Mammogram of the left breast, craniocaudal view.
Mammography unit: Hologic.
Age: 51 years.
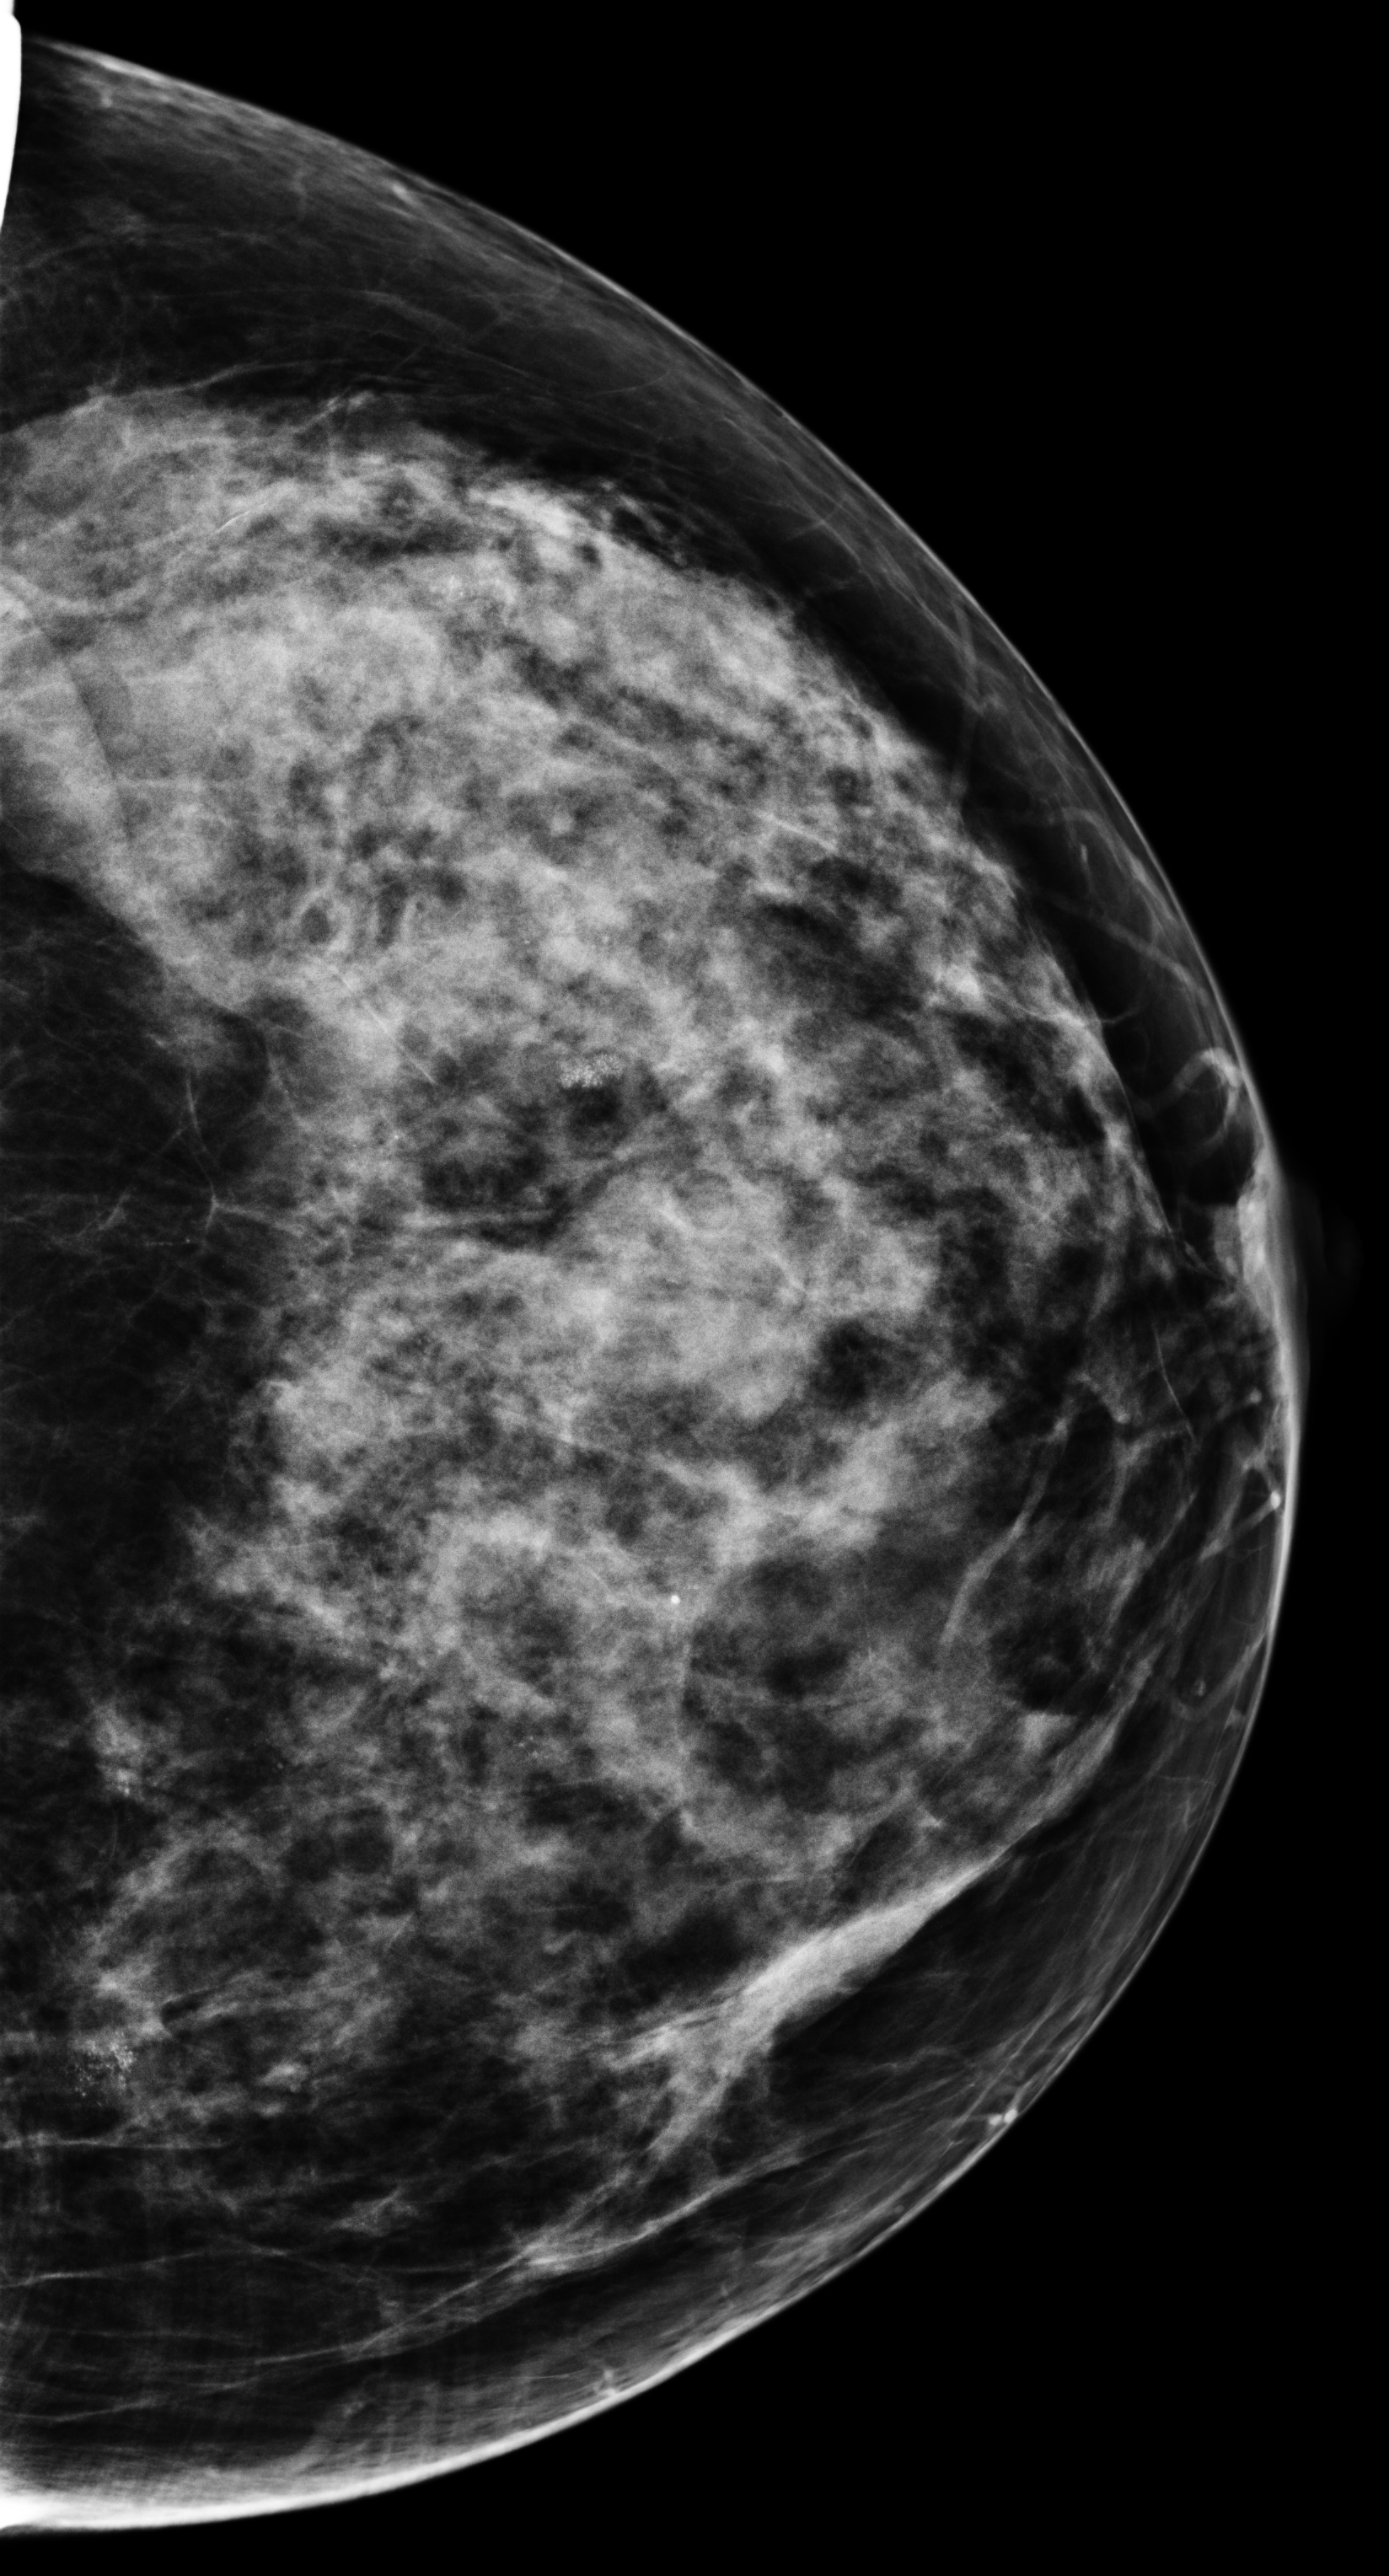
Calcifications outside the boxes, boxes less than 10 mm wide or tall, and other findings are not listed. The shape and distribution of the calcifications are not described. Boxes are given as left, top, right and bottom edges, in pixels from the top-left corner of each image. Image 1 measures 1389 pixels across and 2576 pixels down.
Marked calcifications in image 1: {"left": 39, "top": 1954, "right": 179, "bottom": 2111}; {"left": 404, "top": 824, "right": 652, "bottom": 1108}
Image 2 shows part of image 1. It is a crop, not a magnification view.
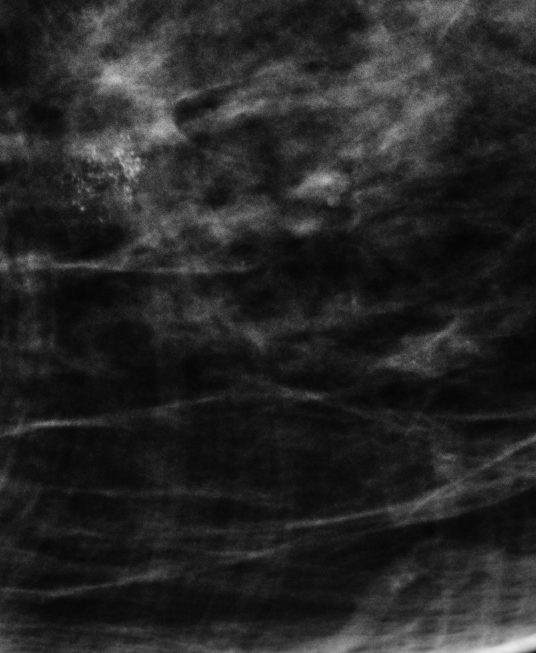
Marked calcifications in image 2: {"left": 29, "top": 42, "right": 195, "bottom": 228}
Image 2 contains the first of the boxes listed for image 1.
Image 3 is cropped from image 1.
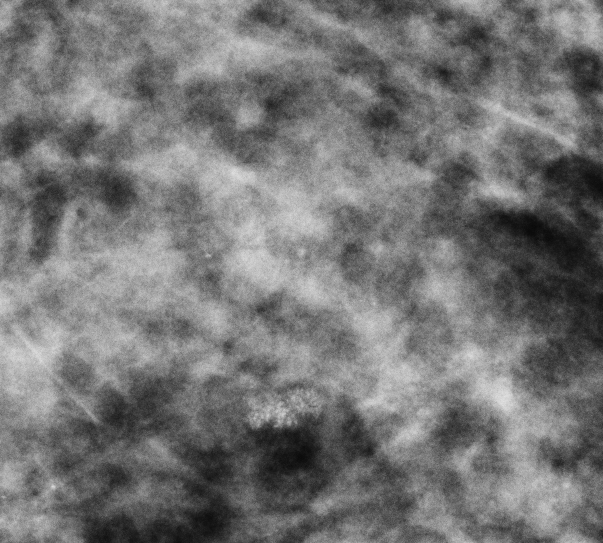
Marked calcifications in image 3: {"left": 62, "top": 116, "right": 356, "bottom": 453}
Image 3 contains the second of the boxes listed for image 1.